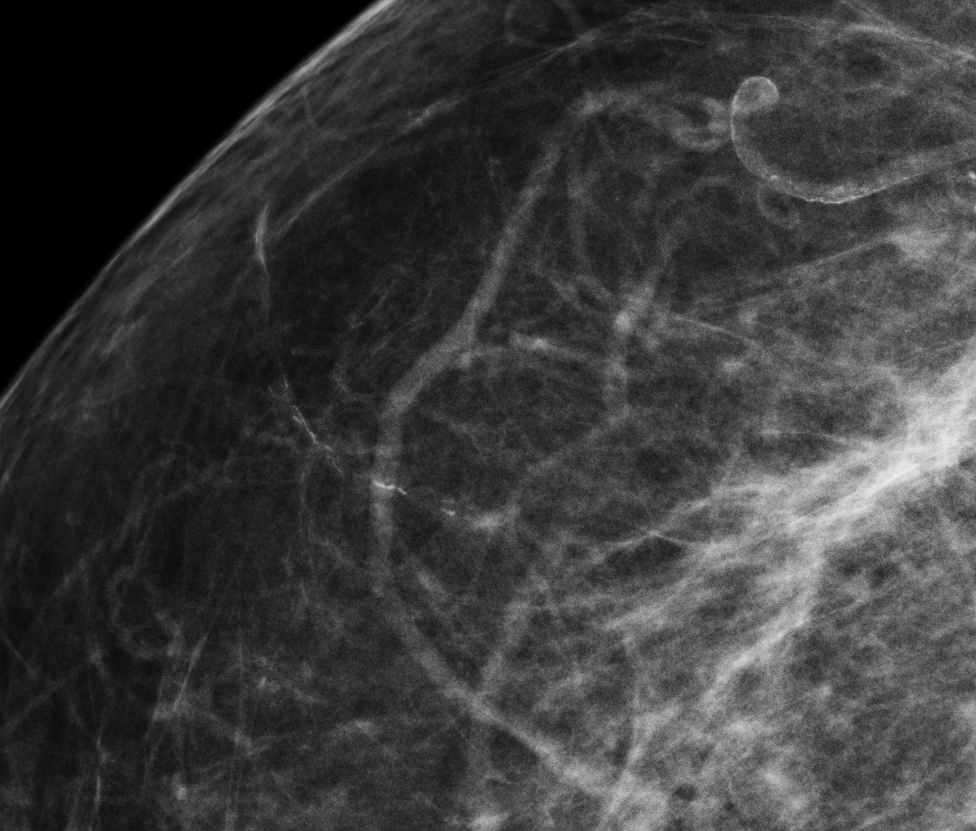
Part of a mammogram, cropped from the full view.
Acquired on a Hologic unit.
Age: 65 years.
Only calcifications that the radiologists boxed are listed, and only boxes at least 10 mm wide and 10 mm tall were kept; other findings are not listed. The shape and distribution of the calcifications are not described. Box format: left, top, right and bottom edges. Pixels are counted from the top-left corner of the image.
Marked calcifications: {"left": 253, "top": 356, "right": 534, "bottom": 601}